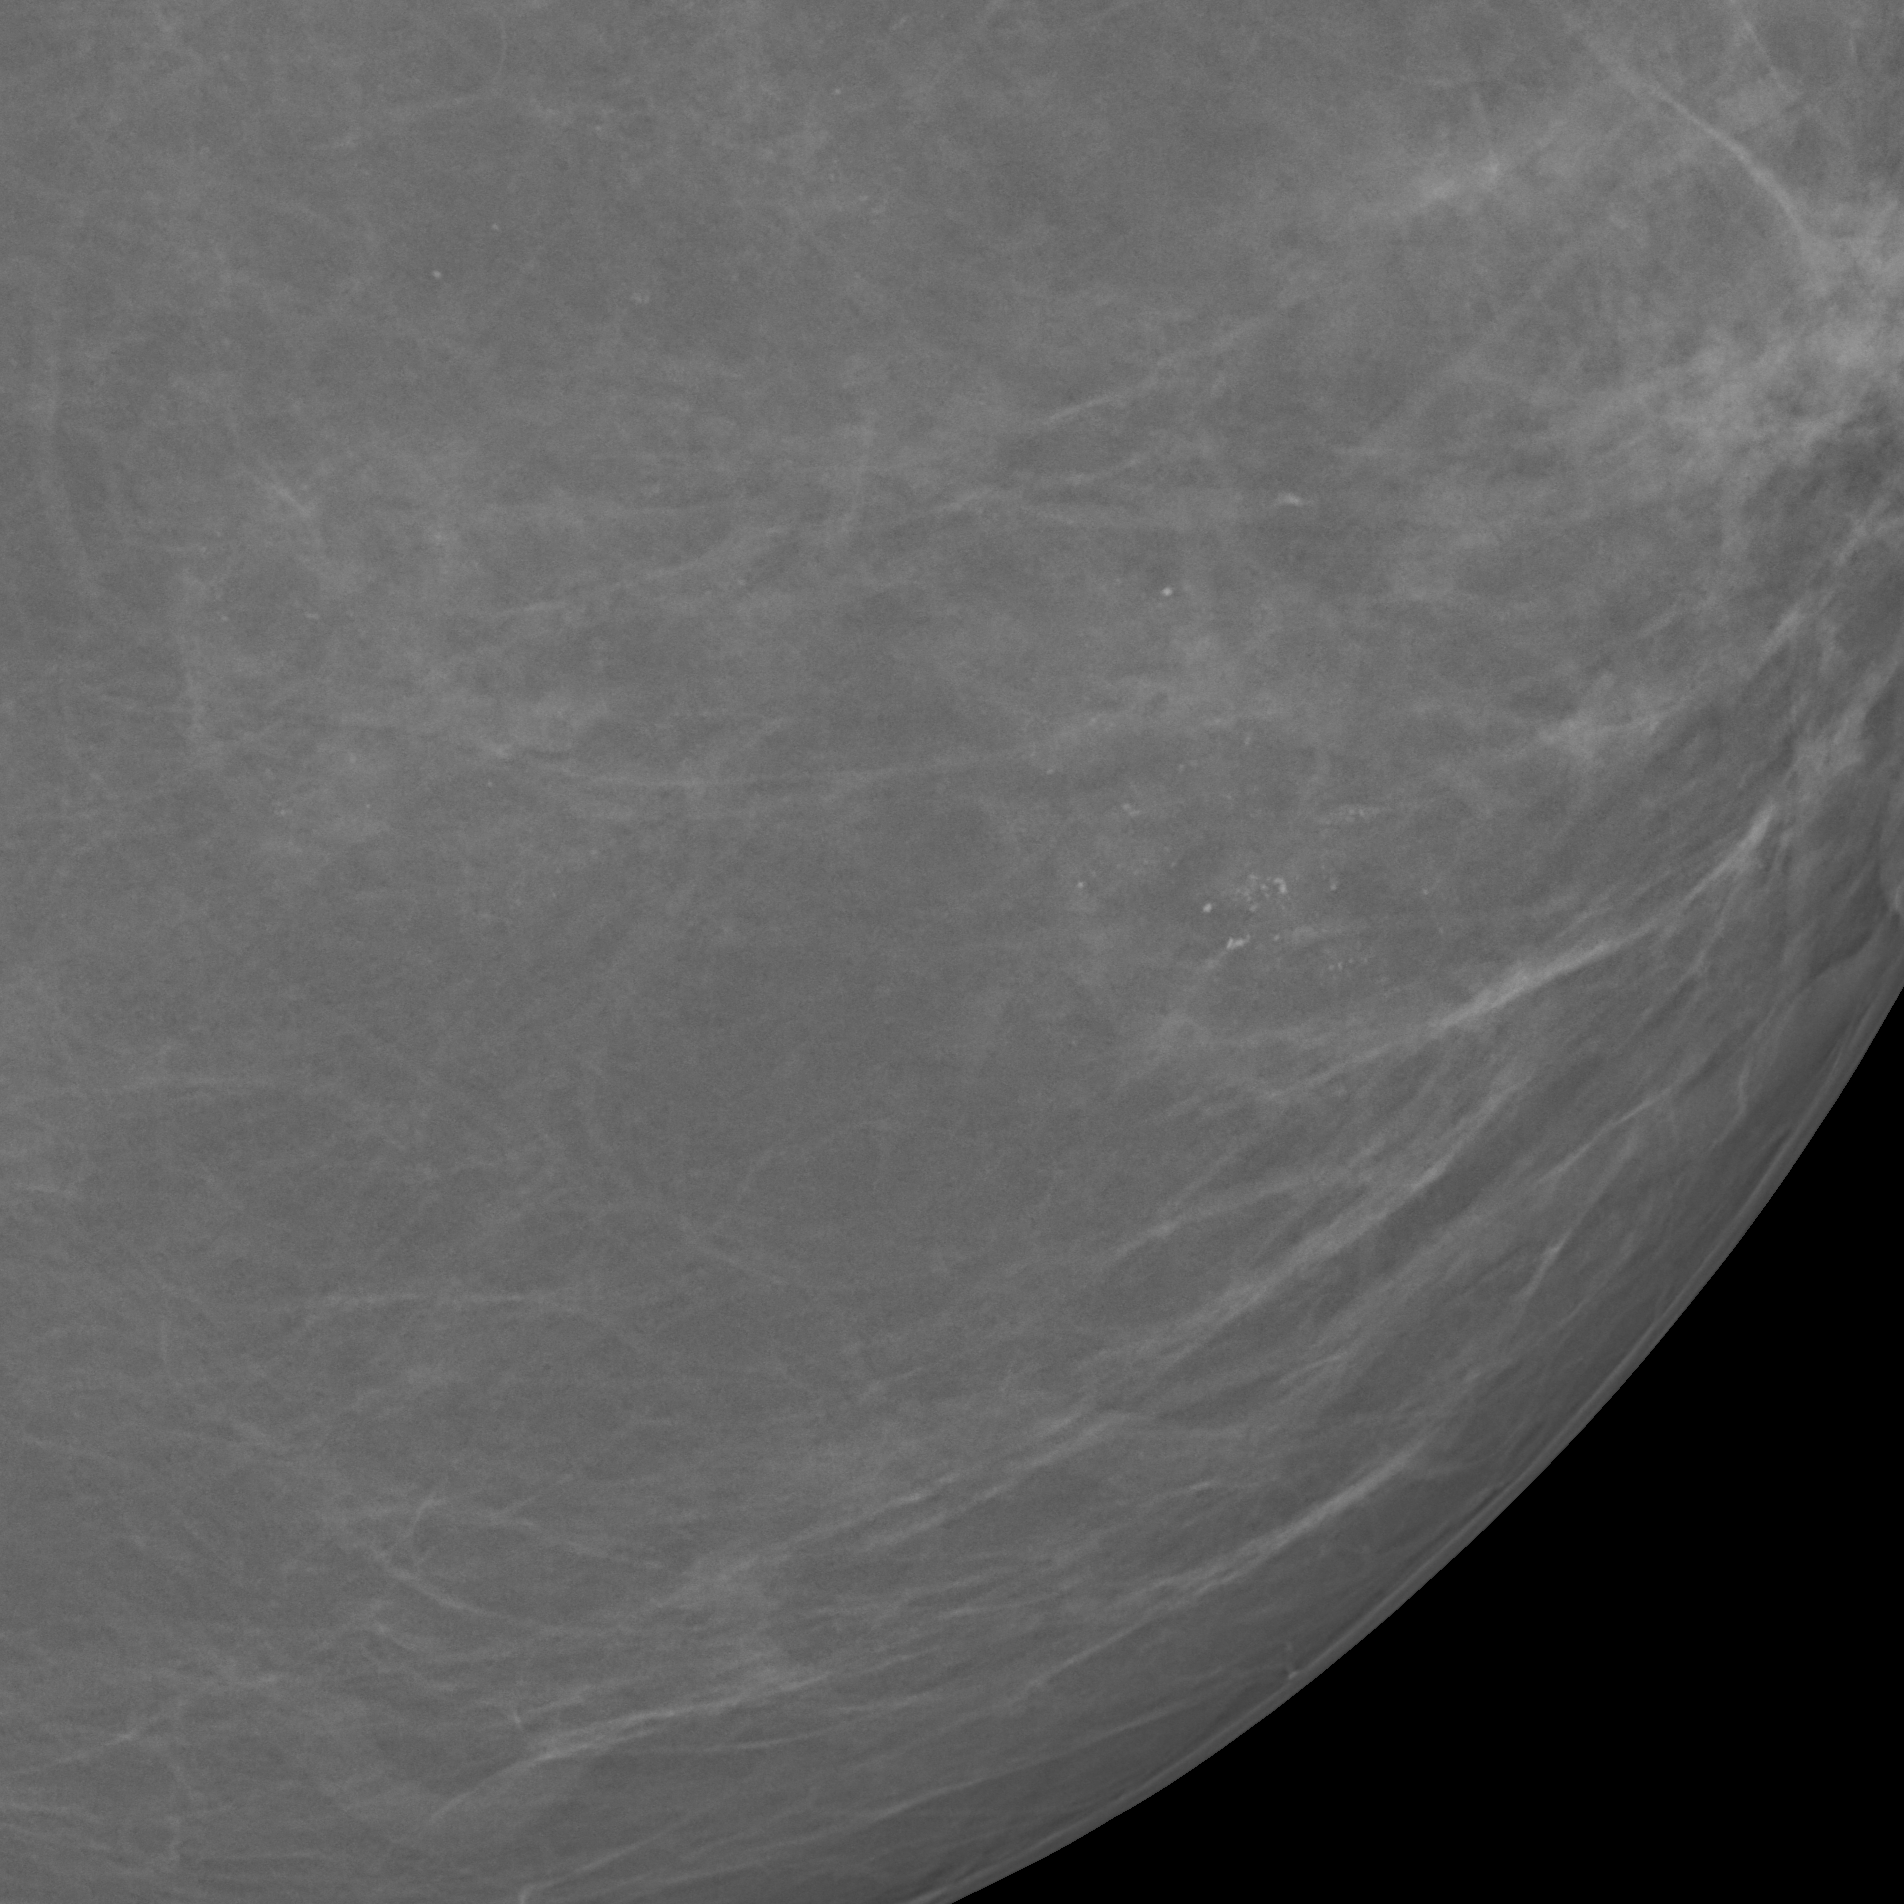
Close-up crop from a mammogram.
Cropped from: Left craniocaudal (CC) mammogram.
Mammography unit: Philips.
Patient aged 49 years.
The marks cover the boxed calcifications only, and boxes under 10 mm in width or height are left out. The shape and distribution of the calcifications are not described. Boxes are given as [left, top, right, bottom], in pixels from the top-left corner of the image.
{"finding": "microcalcifications", "boxes": [[191, 242, 1485, 1121]]}